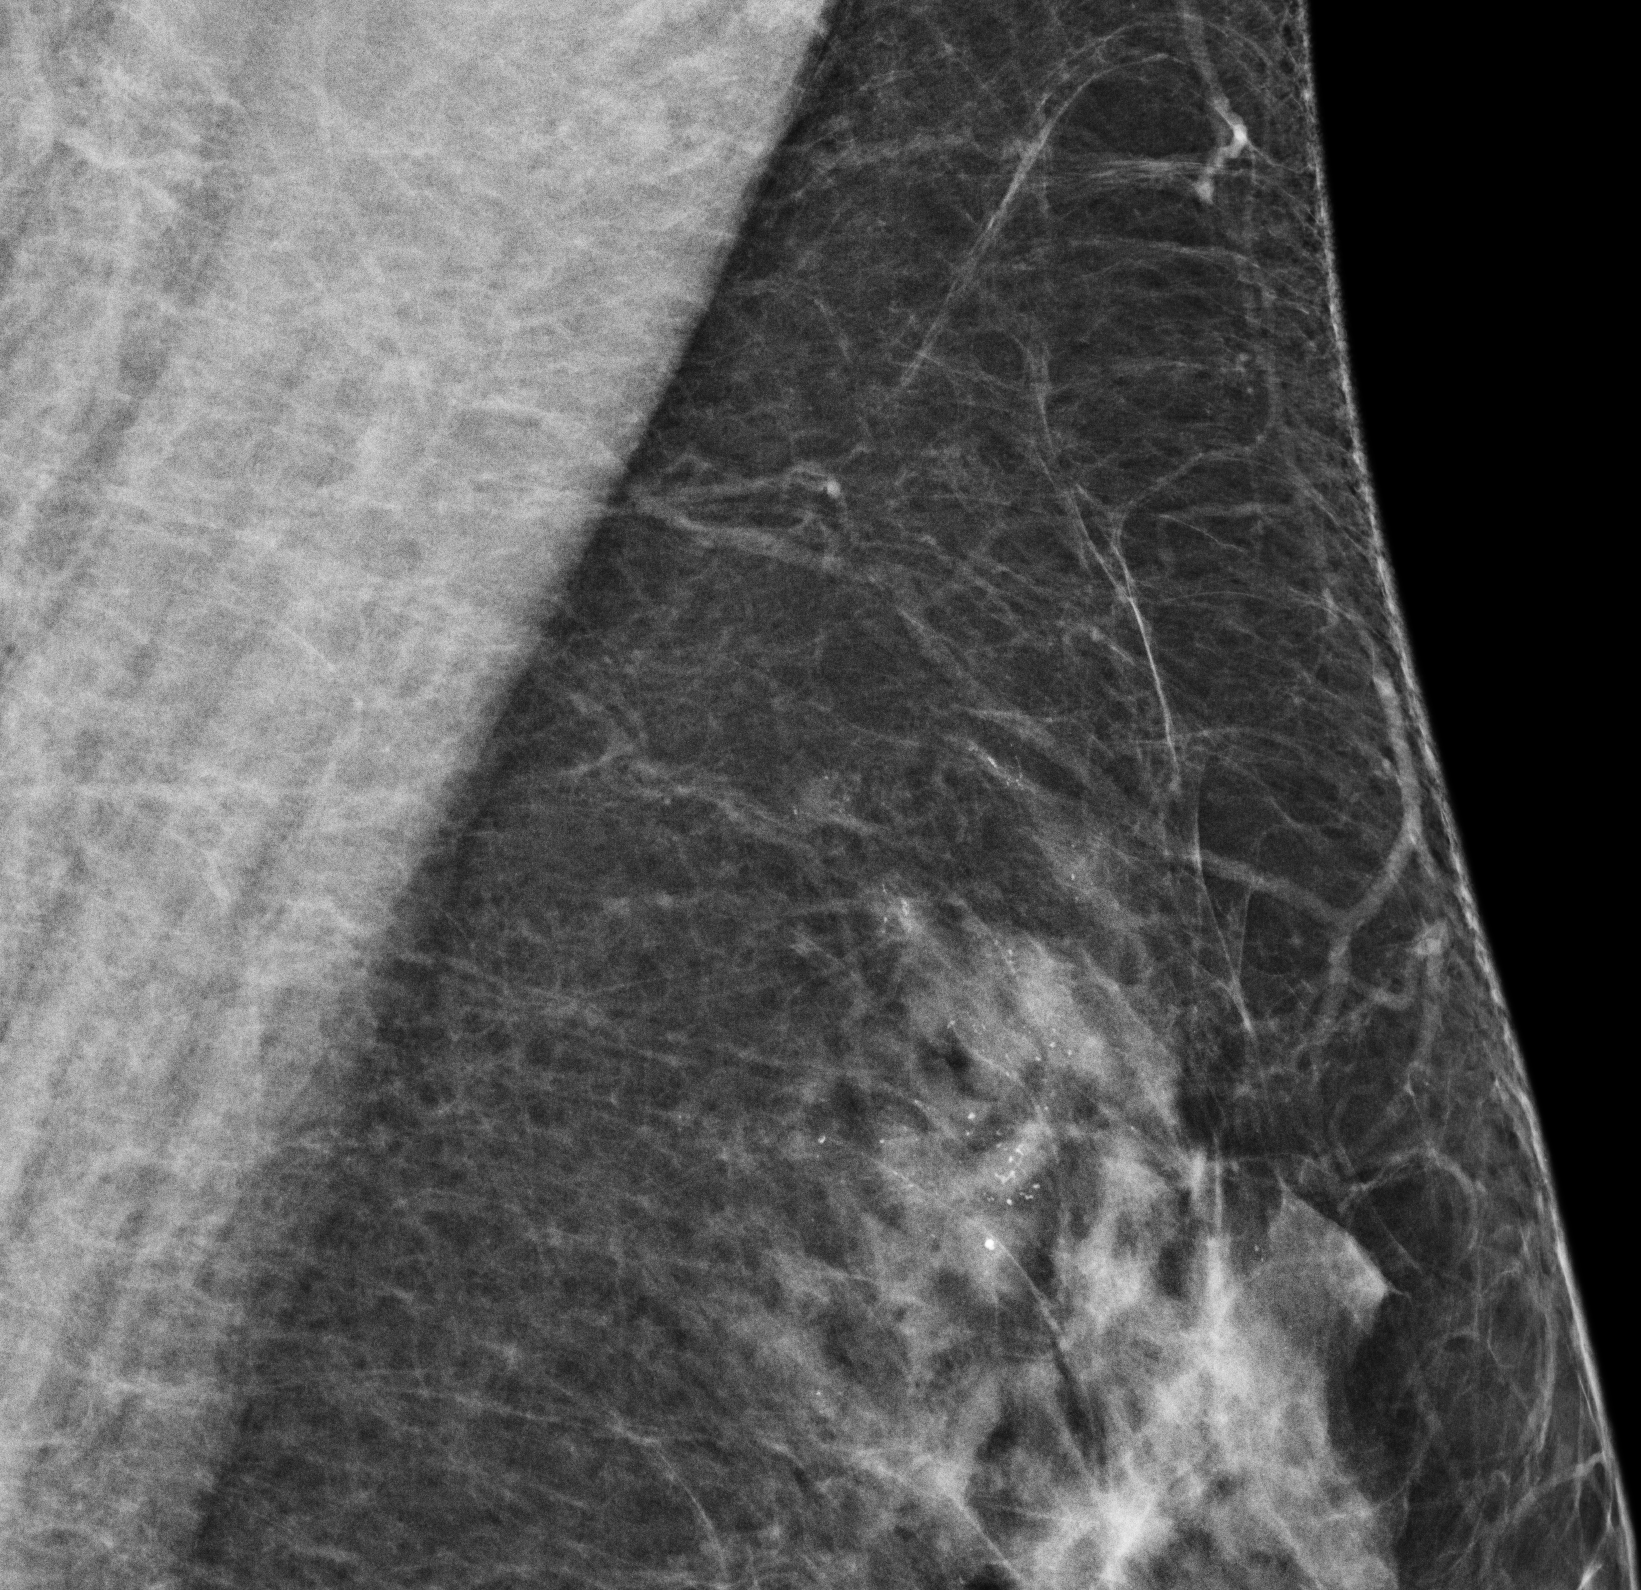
Close-up crop from a mammogram.
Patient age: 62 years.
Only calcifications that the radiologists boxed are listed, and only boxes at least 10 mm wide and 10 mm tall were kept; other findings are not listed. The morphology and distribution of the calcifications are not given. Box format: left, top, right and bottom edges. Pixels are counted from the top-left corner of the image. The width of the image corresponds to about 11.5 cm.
Marked: calcifications, at {"left": 748, "top": 729, "right": 1209, "bottom": 1284}.
The box measures about 32 x 39 mm (width x height).